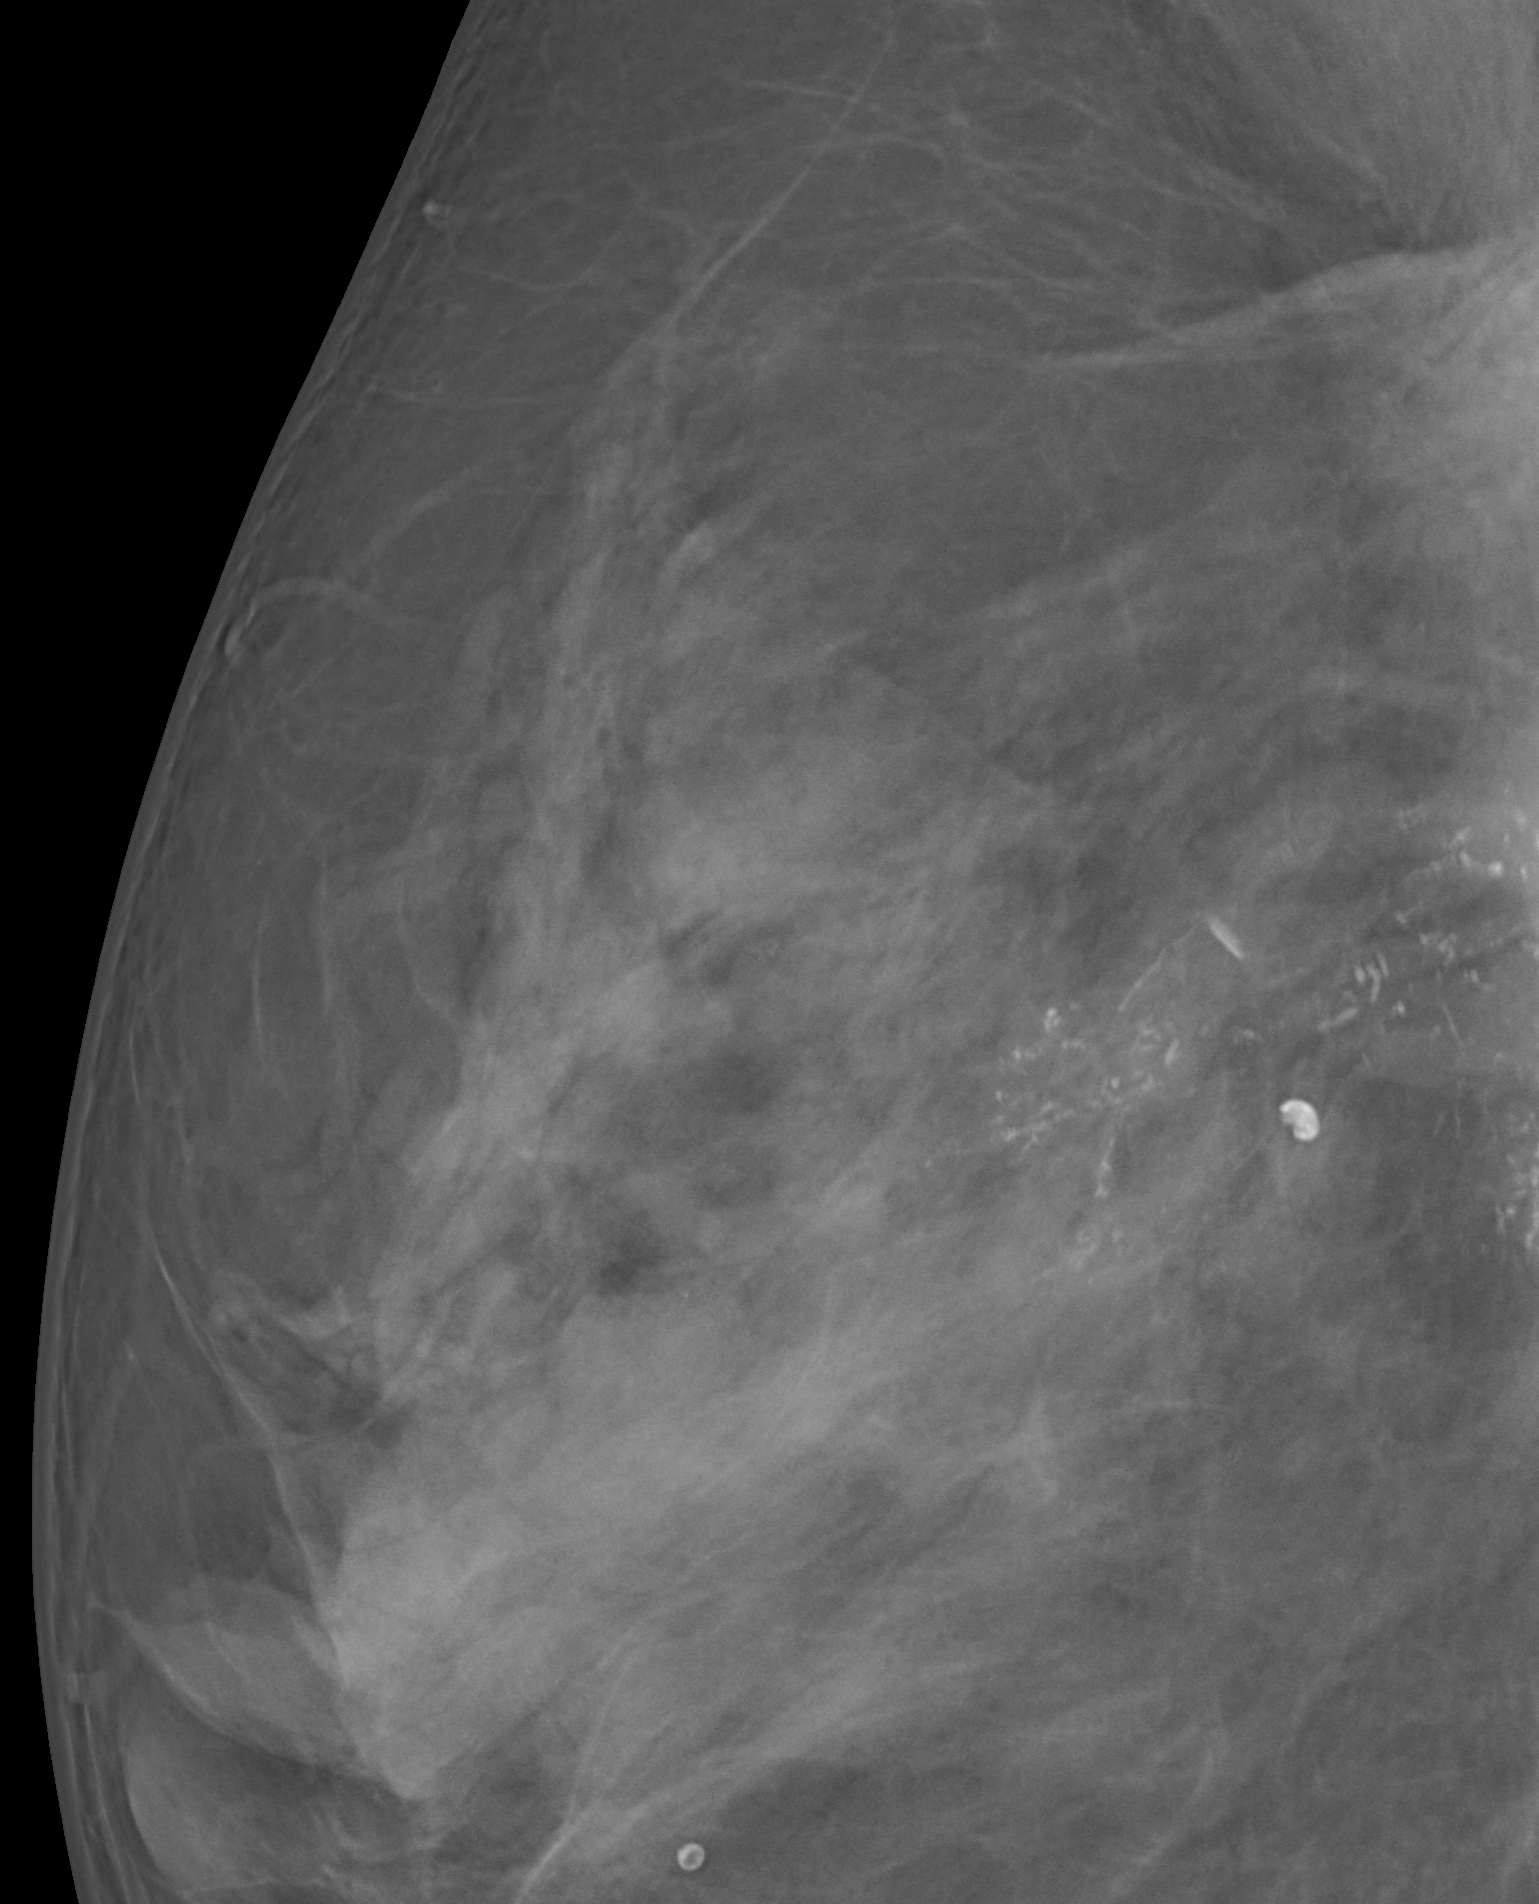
Cropped detail of a digital mammogram.
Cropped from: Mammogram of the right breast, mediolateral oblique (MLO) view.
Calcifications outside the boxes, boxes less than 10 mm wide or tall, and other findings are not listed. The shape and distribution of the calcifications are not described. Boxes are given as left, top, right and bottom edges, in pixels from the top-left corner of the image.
Marked: microcalcifications, at (left=949, top=786, right=1539, bottom=1355).